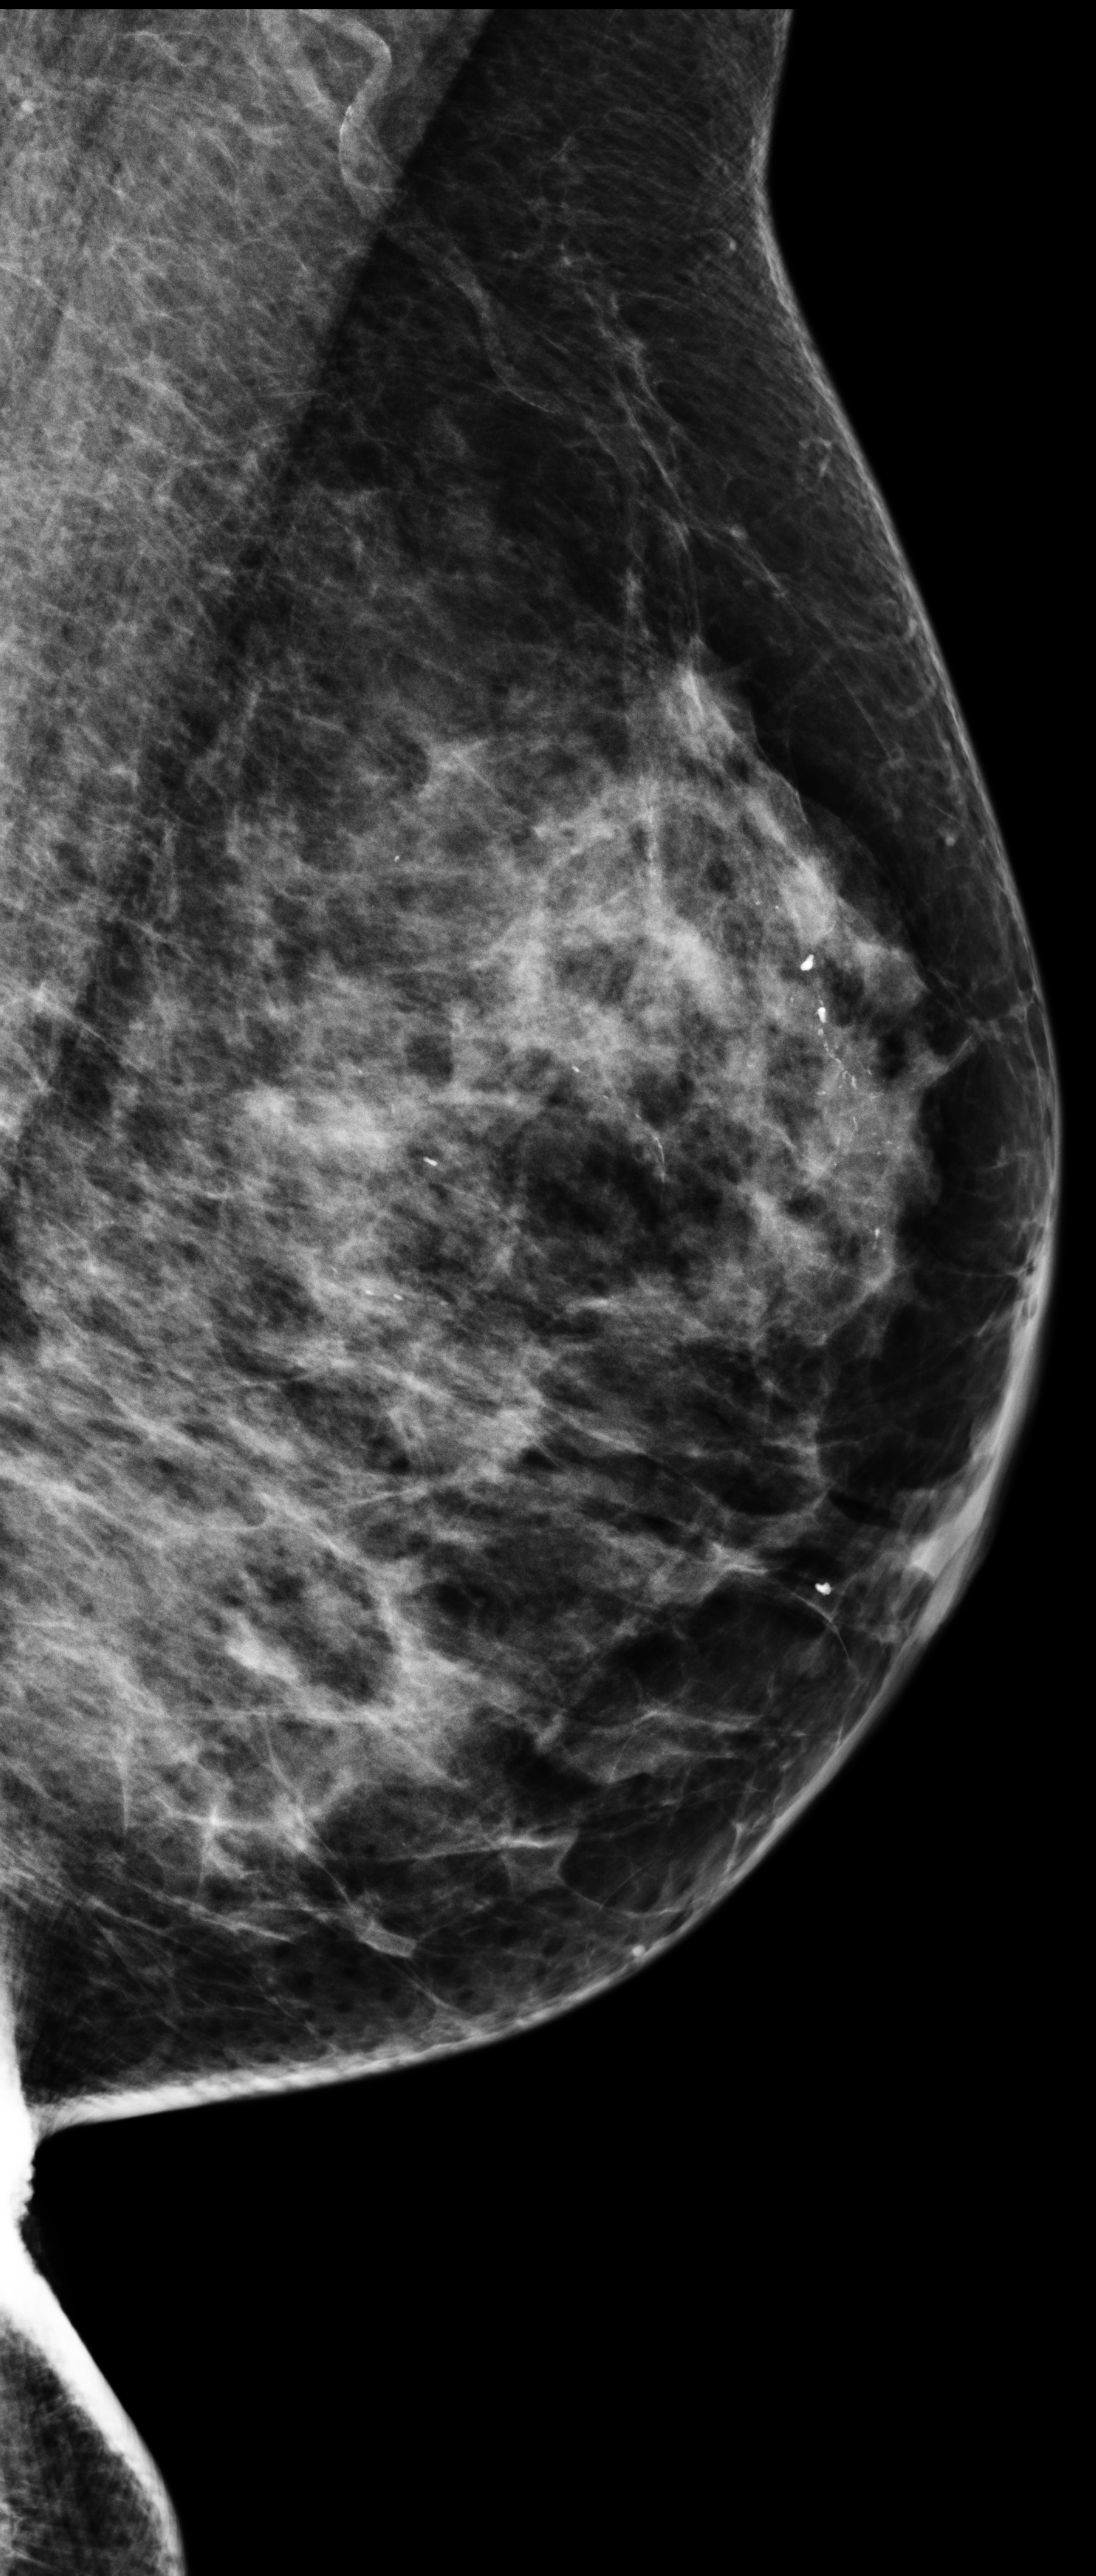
Examination: mammography. Left breast, mediolateral oblique (MLO) view.
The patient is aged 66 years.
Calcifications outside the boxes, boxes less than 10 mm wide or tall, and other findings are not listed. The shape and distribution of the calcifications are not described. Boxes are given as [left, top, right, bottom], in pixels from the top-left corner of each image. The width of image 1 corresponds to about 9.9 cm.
Marked microcalcifications in image 1: [567, 885, 943, 1290]
Box size (width x height): about 34 x 37 mm
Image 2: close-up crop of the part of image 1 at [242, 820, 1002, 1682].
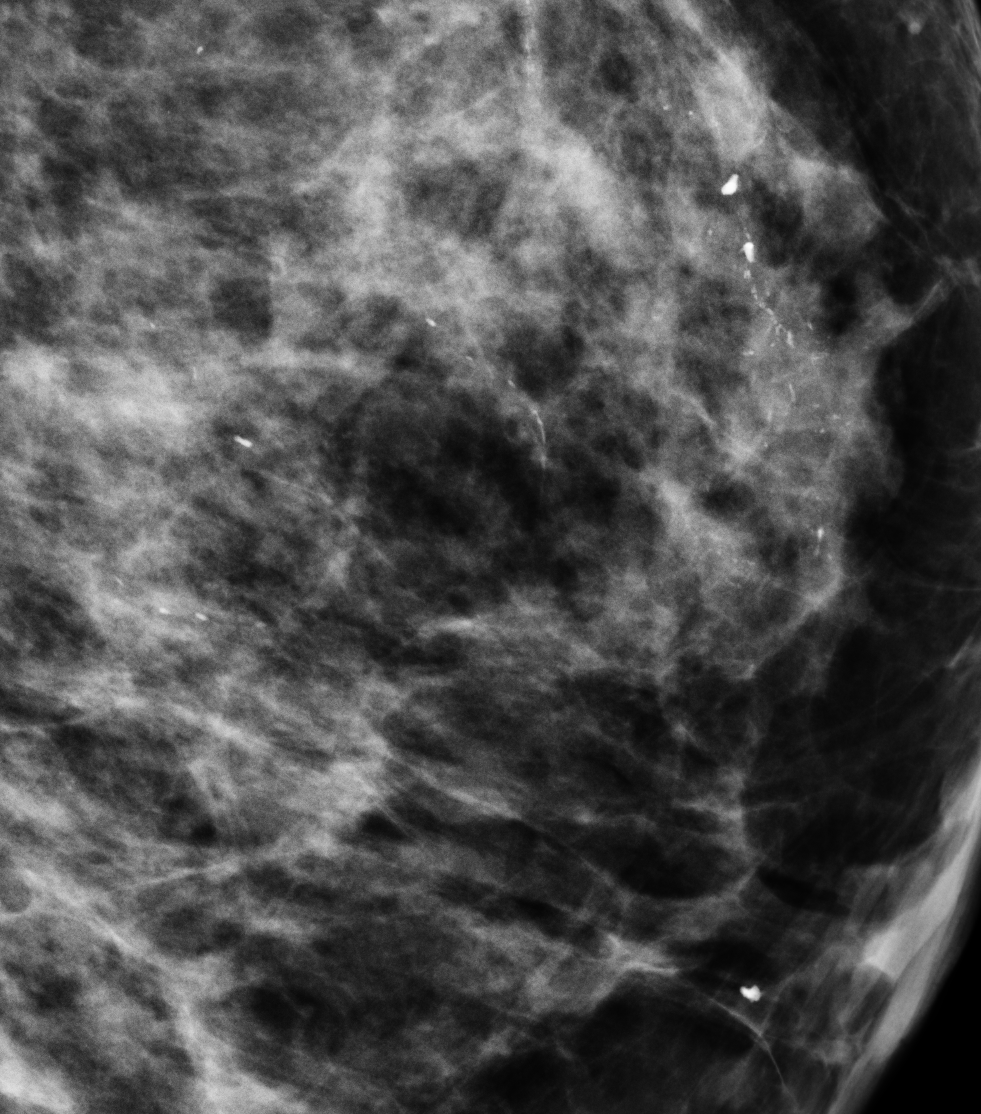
Marked microcalcifications in image 2: [419, 85, 905, 607]